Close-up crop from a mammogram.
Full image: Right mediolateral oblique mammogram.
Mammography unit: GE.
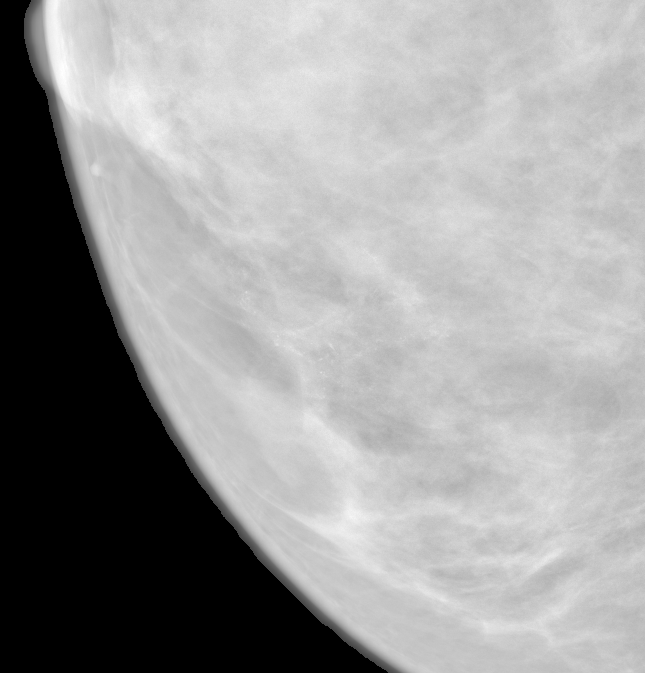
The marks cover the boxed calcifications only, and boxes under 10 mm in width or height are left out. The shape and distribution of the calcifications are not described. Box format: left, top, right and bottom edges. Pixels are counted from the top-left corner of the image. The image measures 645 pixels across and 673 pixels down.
The radiologists marked microcalcifications: {"left": 225, "top": 273, "right": 374, "bottom": 391}.